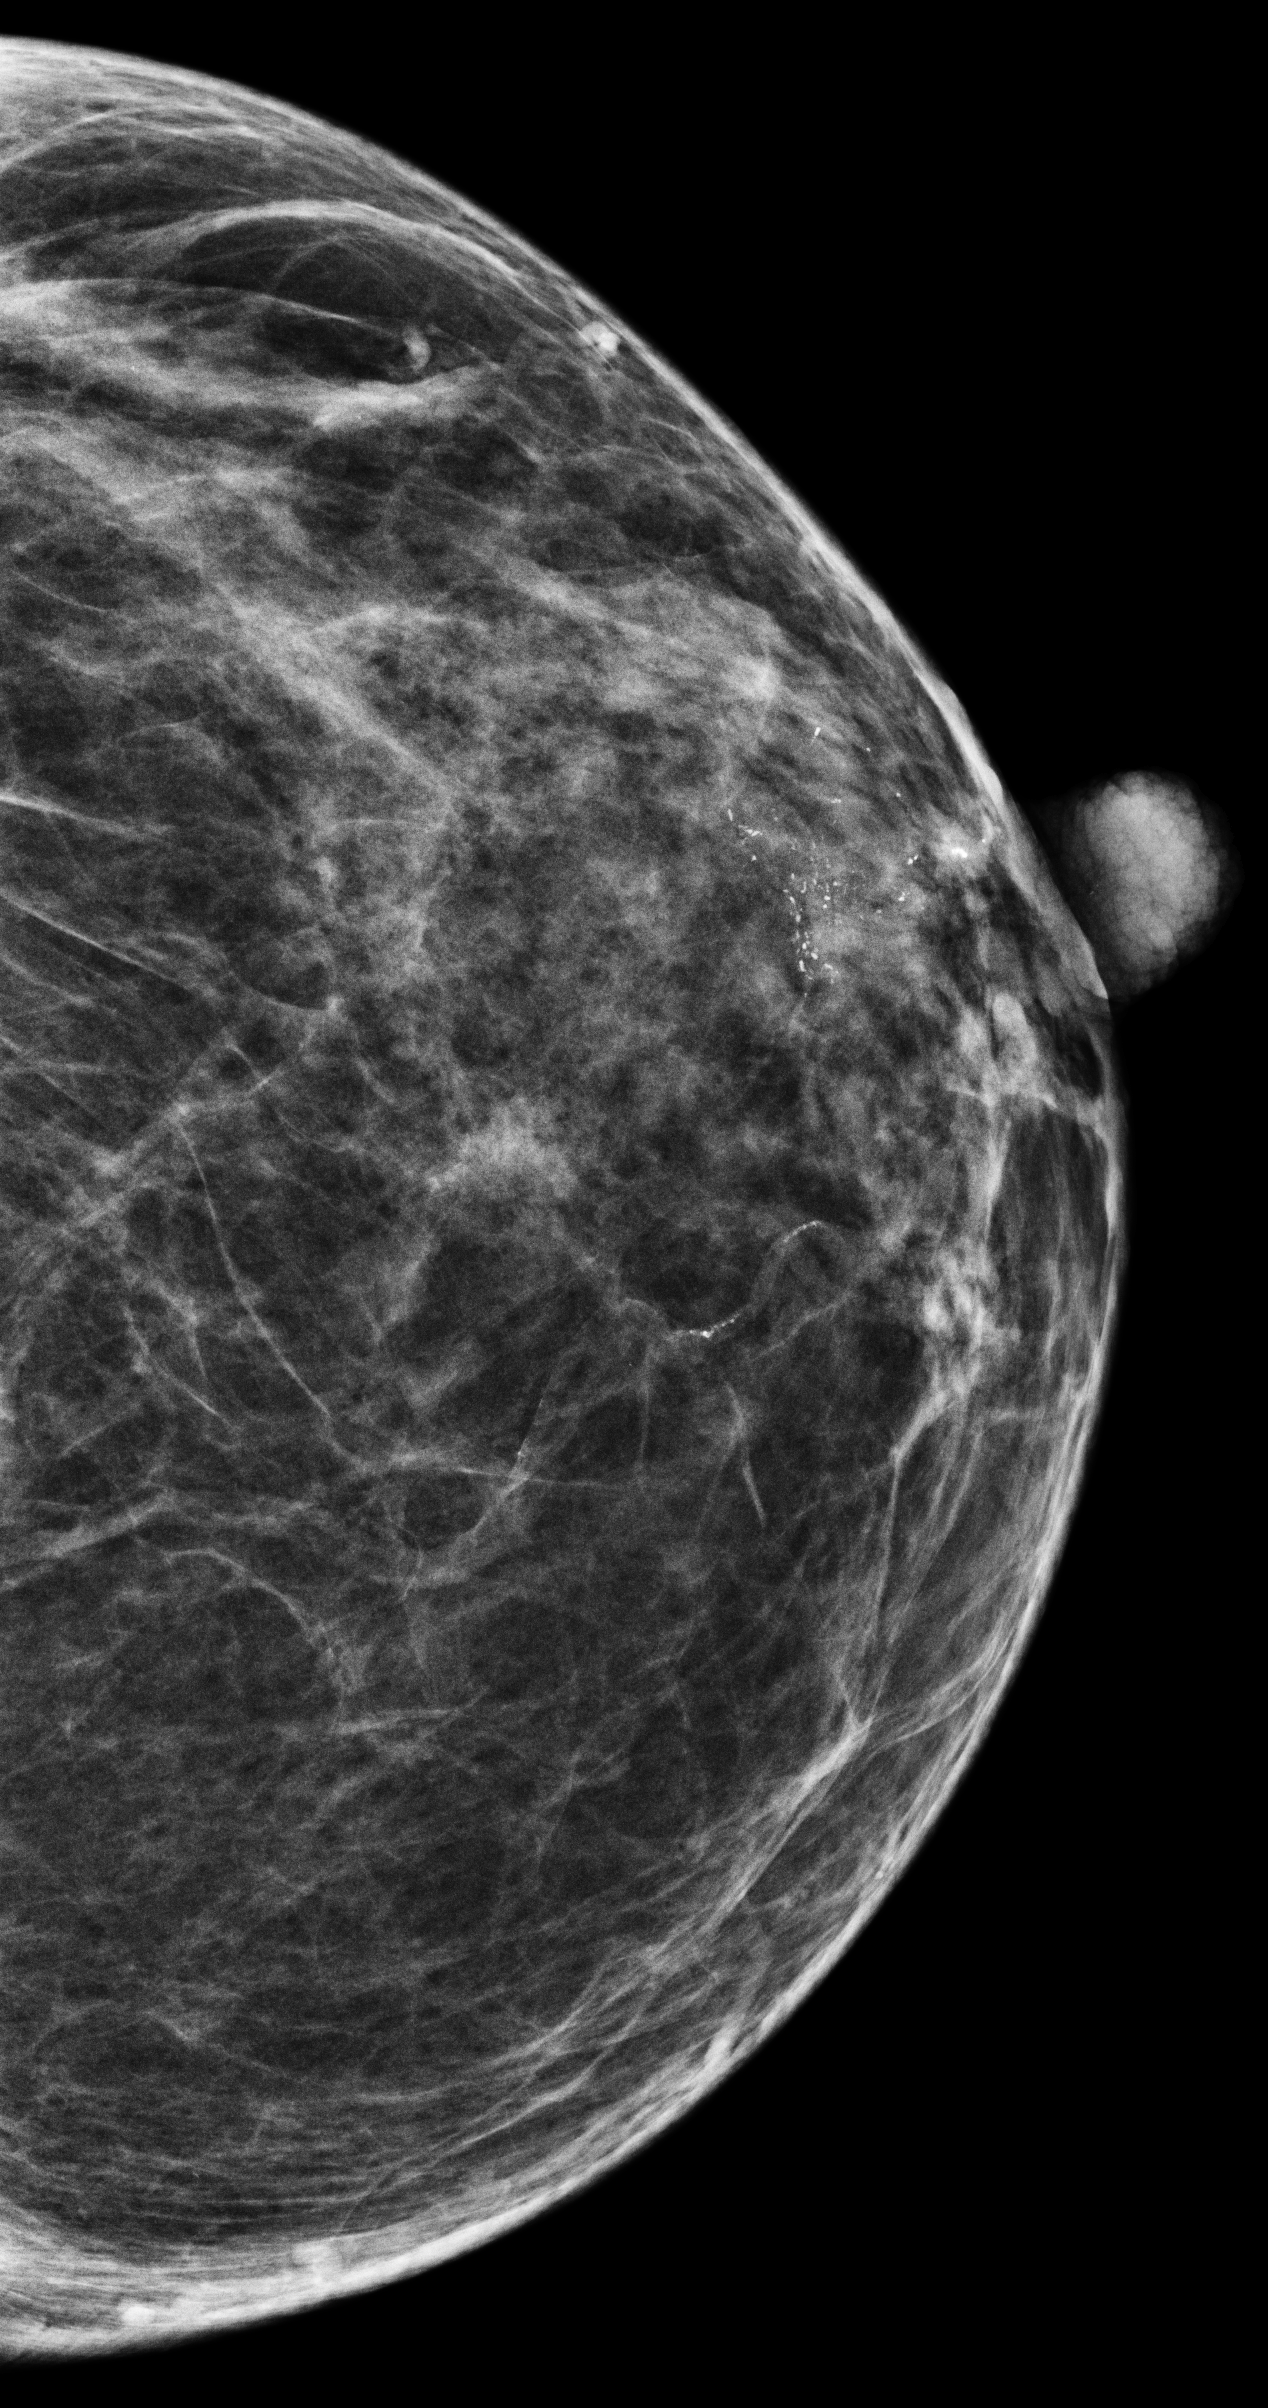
Digital mammography, left breast, CC projection.
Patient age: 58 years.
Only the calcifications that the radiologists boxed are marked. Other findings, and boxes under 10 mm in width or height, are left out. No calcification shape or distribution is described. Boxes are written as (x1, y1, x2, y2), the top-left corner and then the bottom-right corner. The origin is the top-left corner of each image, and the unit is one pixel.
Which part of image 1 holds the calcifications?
Marked in image 1: calcifications, at (722, 766, 966, 1018).
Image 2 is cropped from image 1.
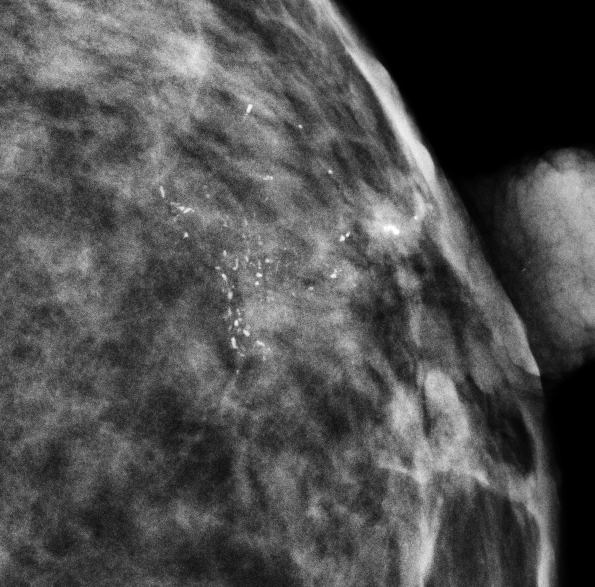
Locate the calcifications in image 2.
Calcifications are marked in image 2 (one box): (154, 143, 398, 395).